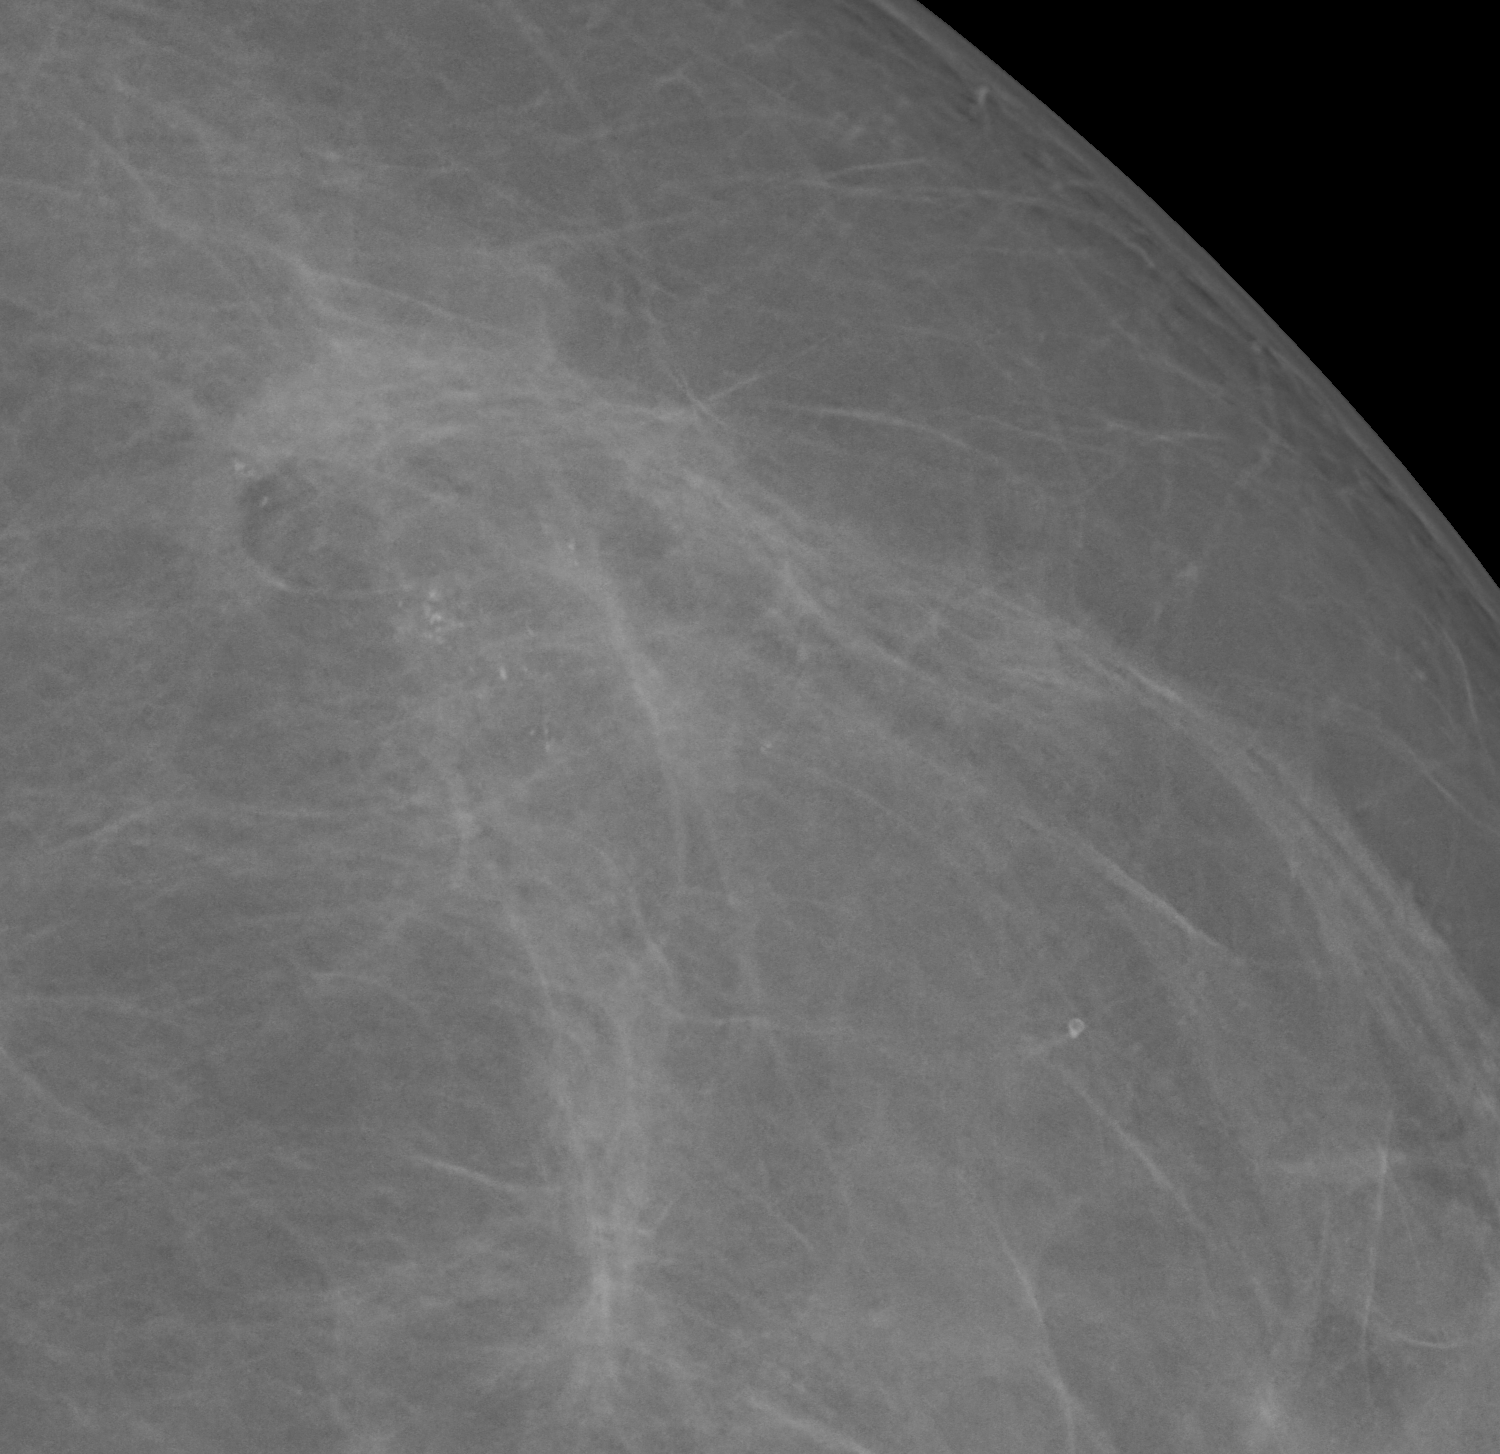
Close-up crop from a mammogram.
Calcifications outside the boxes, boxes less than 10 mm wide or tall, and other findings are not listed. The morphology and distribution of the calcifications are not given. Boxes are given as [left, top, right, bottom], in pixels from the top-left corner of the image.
{"finding": "microcalcifications", "boxes": [[166, 402, 605, 793]]}